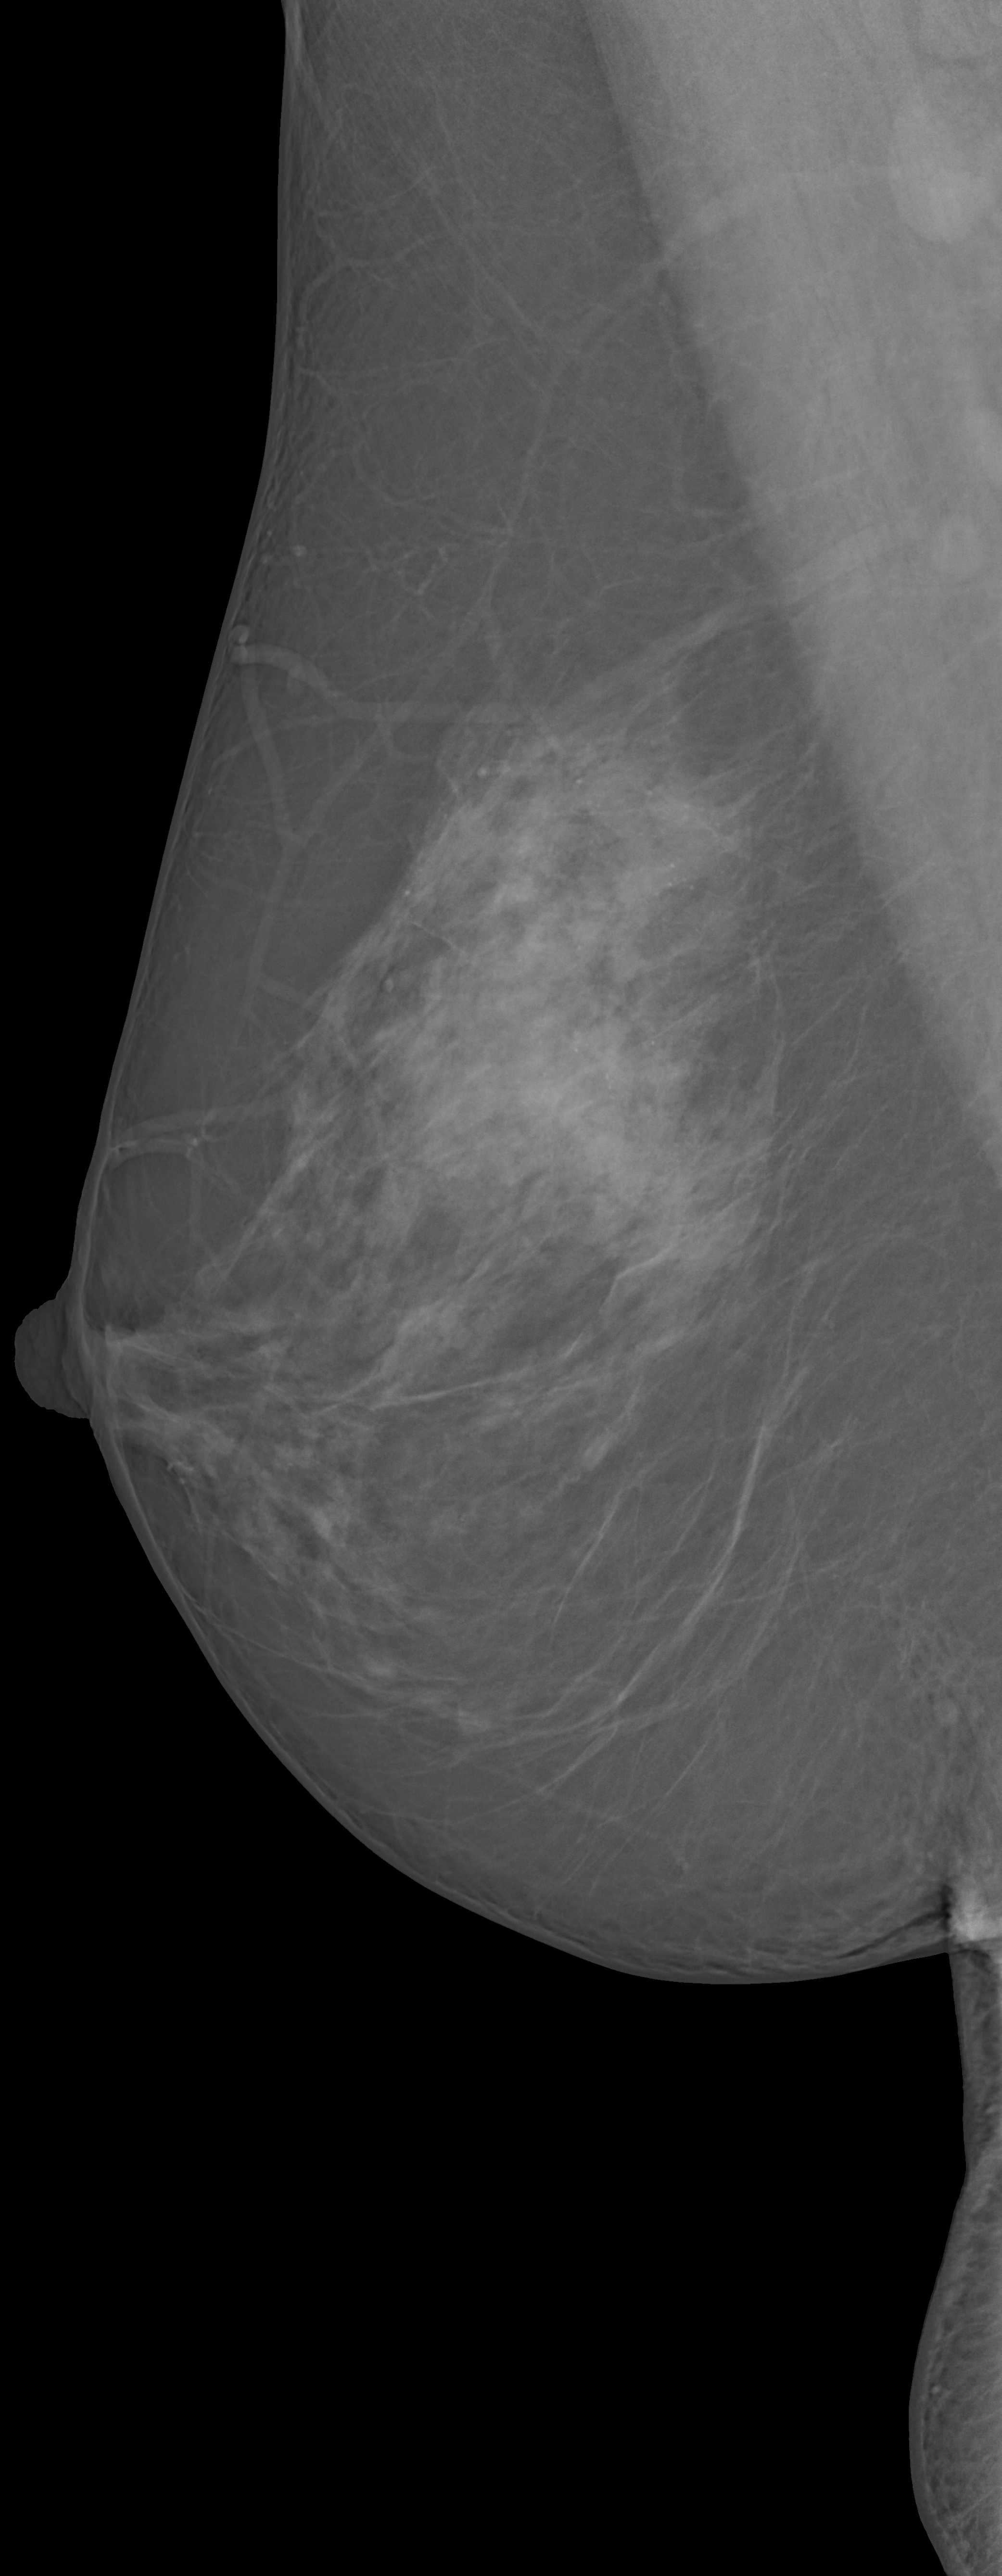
Digital mammography, right breast, mediolateral oblique projection.
Mammography unit: Philips.
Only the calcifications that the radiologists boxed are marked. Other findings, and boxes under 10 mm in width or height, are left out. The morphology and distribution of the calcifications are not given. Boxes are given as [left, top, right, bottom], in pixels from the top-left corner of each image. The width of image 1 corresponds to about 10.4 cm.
In image 1, one box marks microcalcifications, at [389, 749, 763, 1276].
Size of the box: about 39 x 55 mm (width x height).
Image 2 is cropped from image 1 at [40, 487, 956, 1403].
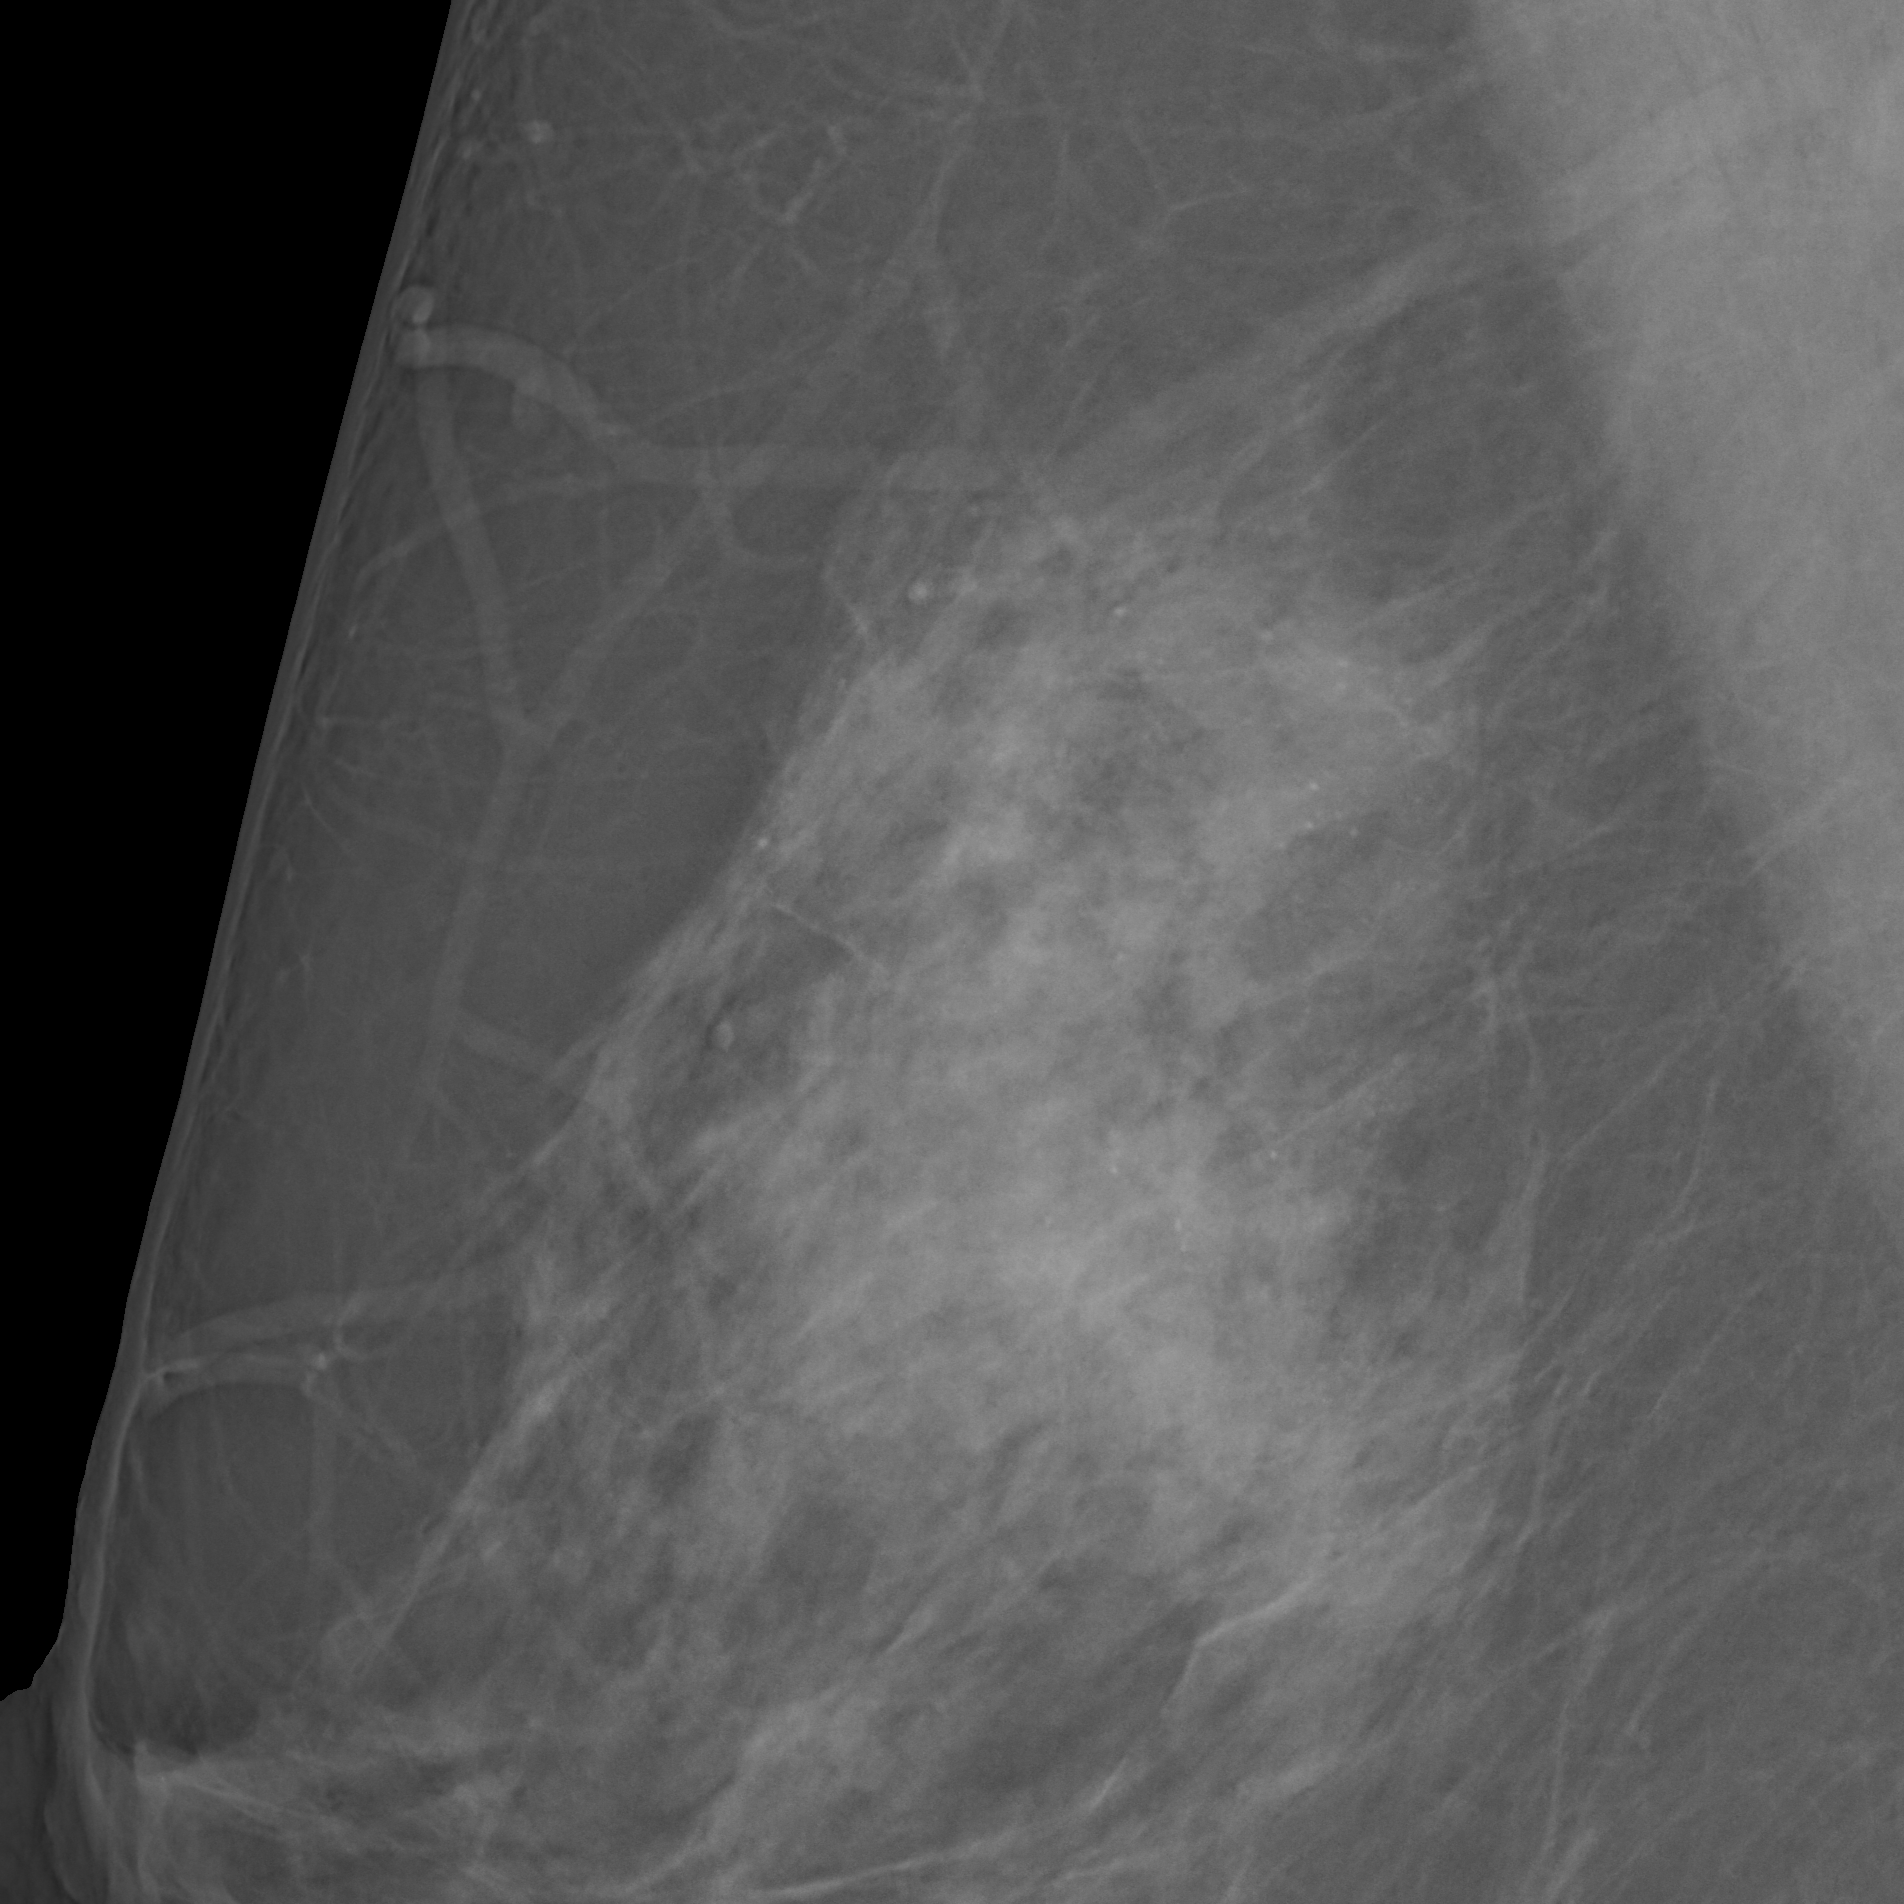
Within this crop (image 2) the box around the marked calcifications lies at [725, 545, 1502, 1639].